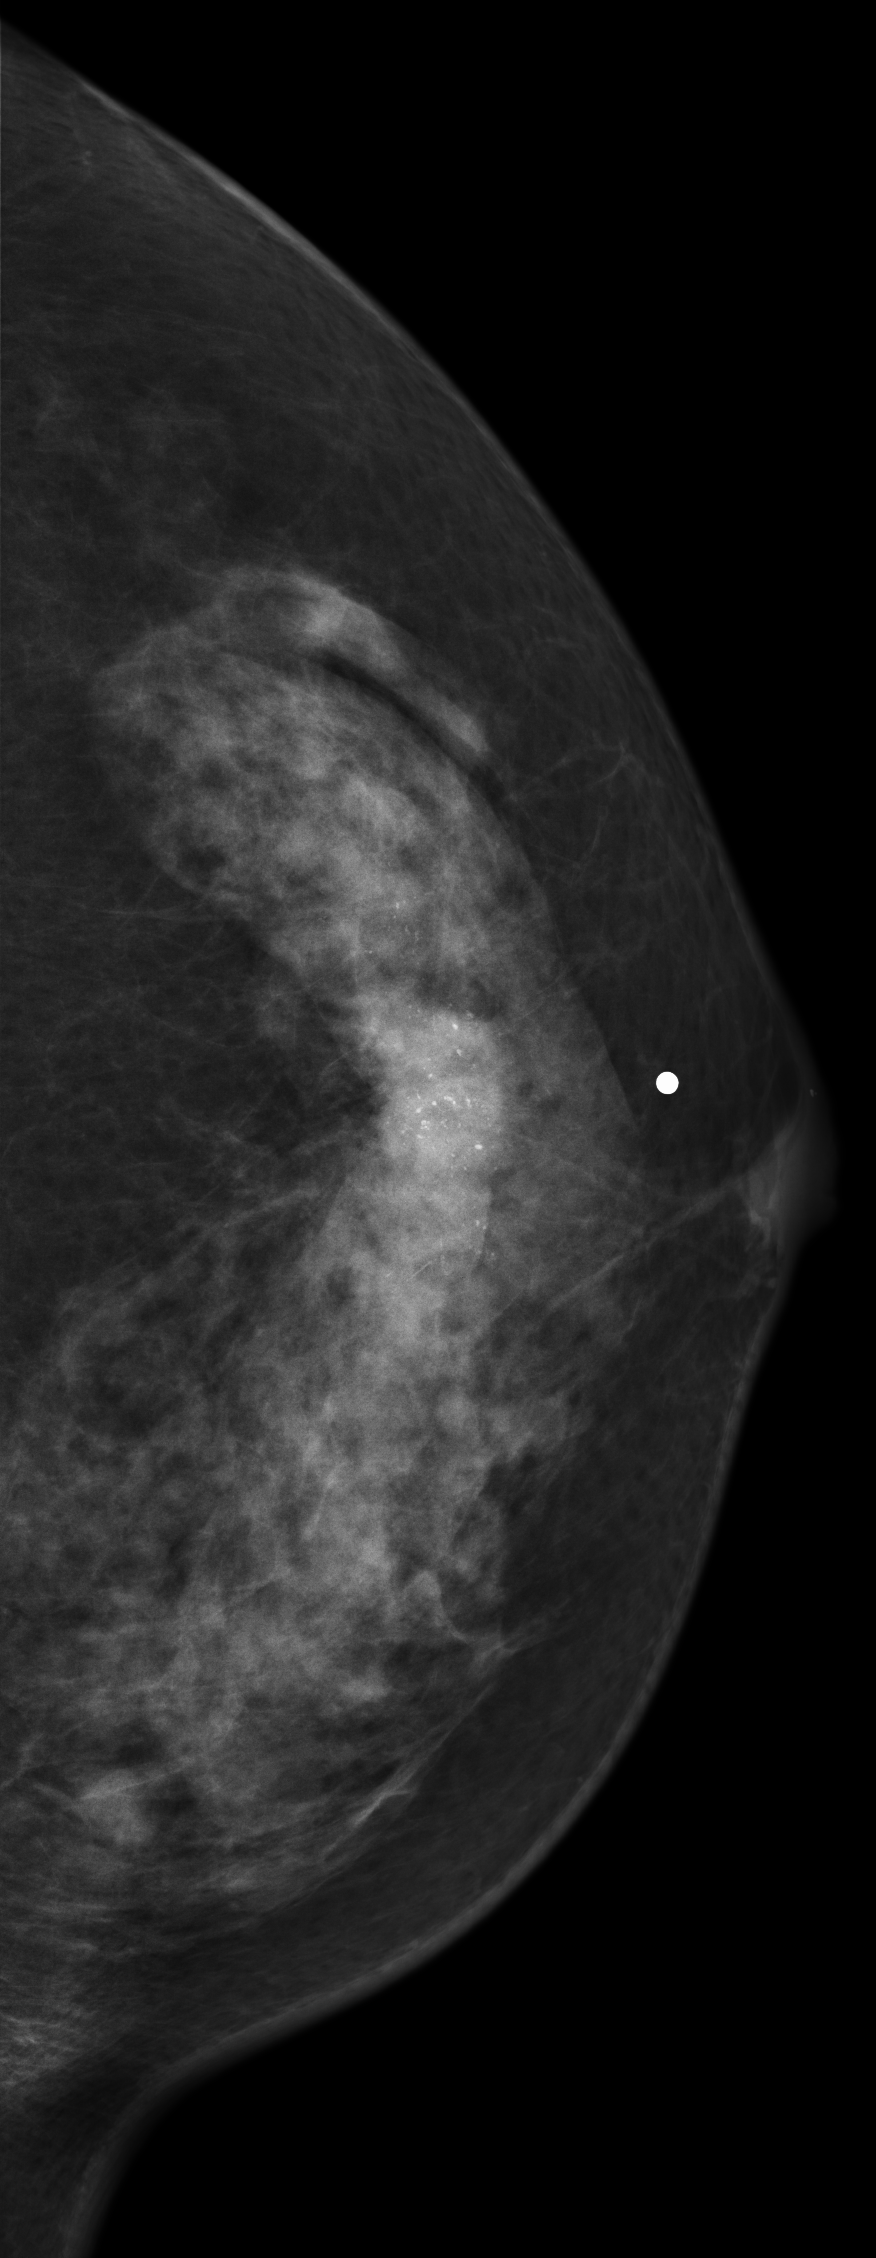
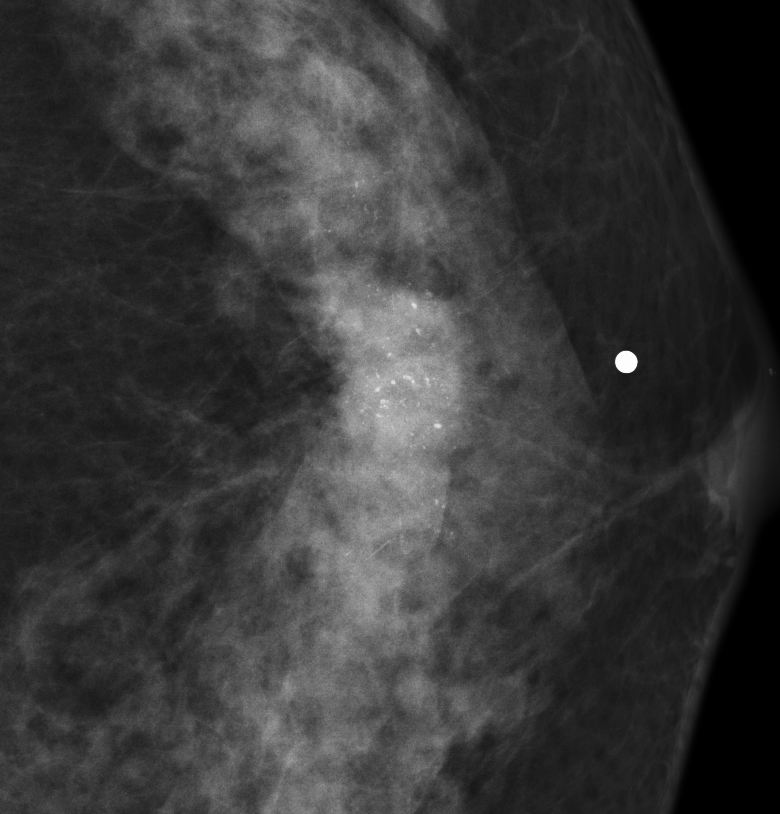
This is the craniocaudal (CC) view of the left breast.
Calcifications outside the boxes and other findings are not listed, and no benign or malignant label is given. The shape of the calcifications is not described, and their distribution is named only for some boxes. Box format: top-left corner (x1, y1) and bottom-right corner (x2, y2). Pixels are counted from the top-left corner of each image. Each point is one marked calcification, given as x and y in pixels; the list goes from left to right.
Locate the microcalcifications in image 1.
Marked in image 1: microcalcifications, at {"x1": 336, "y1": 853, "x2": 521, "y2": 1283}.
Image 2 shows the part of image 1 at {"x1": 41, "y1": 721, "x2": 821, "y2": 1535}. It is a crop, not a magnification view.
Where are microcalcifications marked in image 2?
In image 2, the box around the marked calcifications lies at {"x1": 295, "y1": 132, "x2": 480, "y2": 562}.
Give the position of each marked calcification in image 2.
The radiologists marked 36 calcifications individually in image 2, at {"x": 329, "y": 230}, {"x": 353, "y": 196}, {"x": 356, "y": 184}, {"x": 362, "y": 410}, {"x": 363, "y": 423}, {"x": 365, "y": 209}, {"x": 367, "y": 376}, {"x": 368, "y": 296}, {"x": 369, "y": 285}, {"x": 373, "y": 176}, {"x": 375, "y": 212}, {"x": 377, "y": 289}, {"x": 377, "y": 389}, {"x": 378, "y": 376}, {"x": 378, "y": 415}, {"x": 383, "y": 401}, {"x": 387, "y": 338}, {"x": 389, "y": 354}, {"x": 393, "y": 382}, {"x": 401, "y": 401}, {"x": 408, "y": 377}, {"x": 410, "y": 454}, {"x": 411, "y": 434}, {"x": 411, "y": 446}, {"x": 414, "y": 305}, {"x": 417, "y": 330}, {"x": 418, "y": 403}, {"x": 424, "y": 447}, {"x": 427, "y": 379}, {"x": 436, "y": 501}, {"x": 437, "y": 425}, {"x": 443, "y": 506}, {"x": 447, "y": 398}, {"x": 448, "y": 404}, {"x": 451, "y": 533}, {"x": 454, "y": 447}.